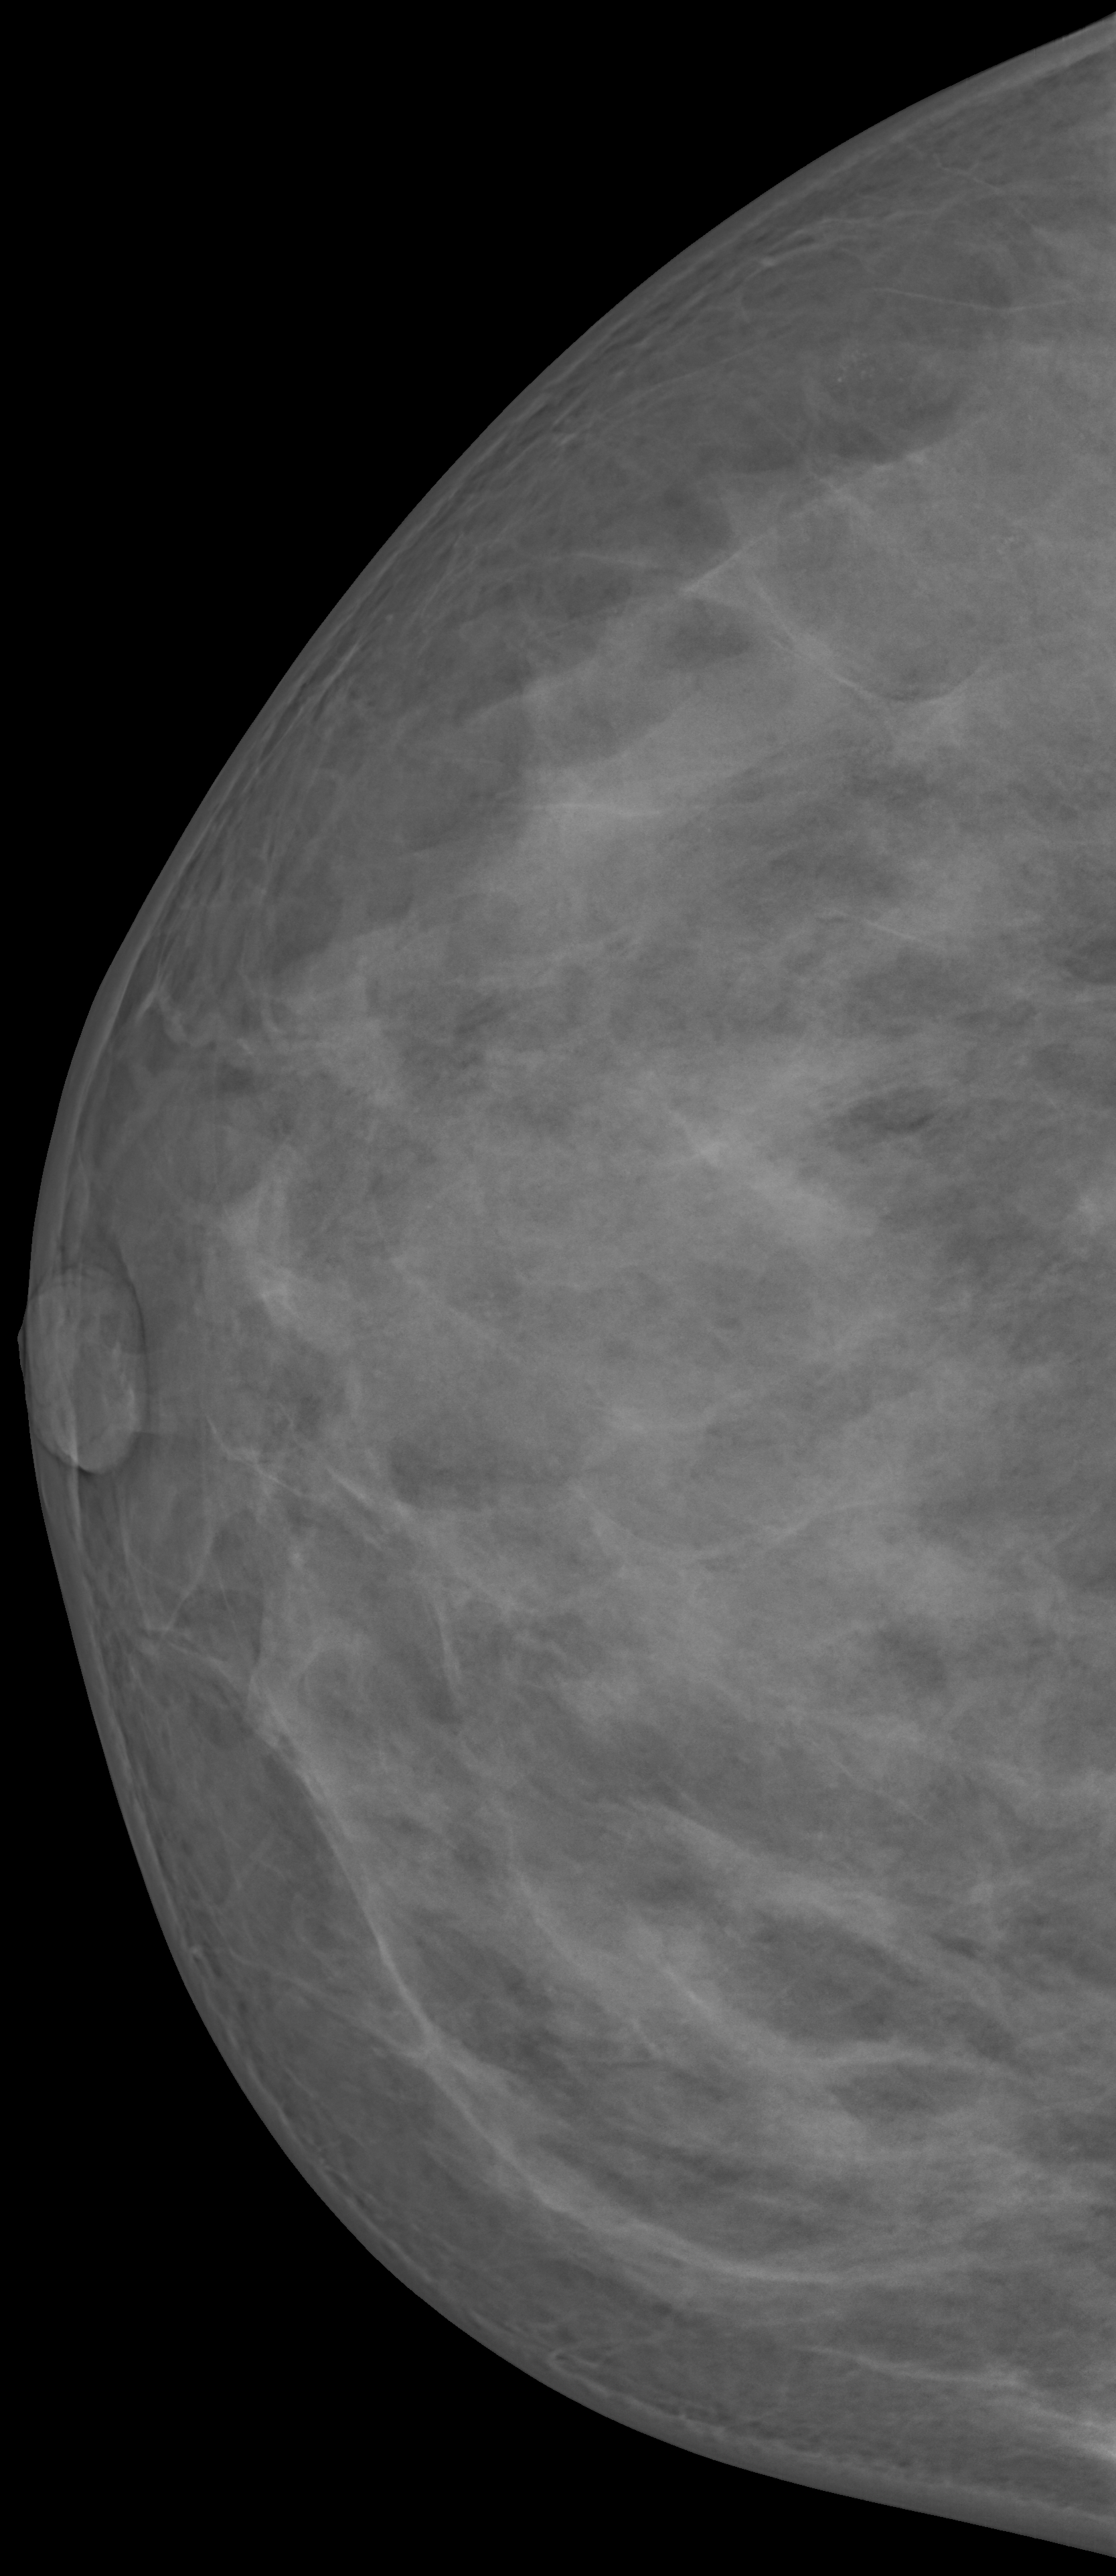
Digital mammography, right breast, craniocaudal (CC) projection.
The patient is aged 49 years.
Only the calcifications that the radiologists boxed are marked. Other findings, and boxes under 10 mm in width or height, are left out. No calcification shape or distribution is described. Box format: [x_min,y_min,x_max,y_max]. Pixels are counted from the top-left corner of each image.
Marked microcalcifications in image 1: [698,375,1116,1103]
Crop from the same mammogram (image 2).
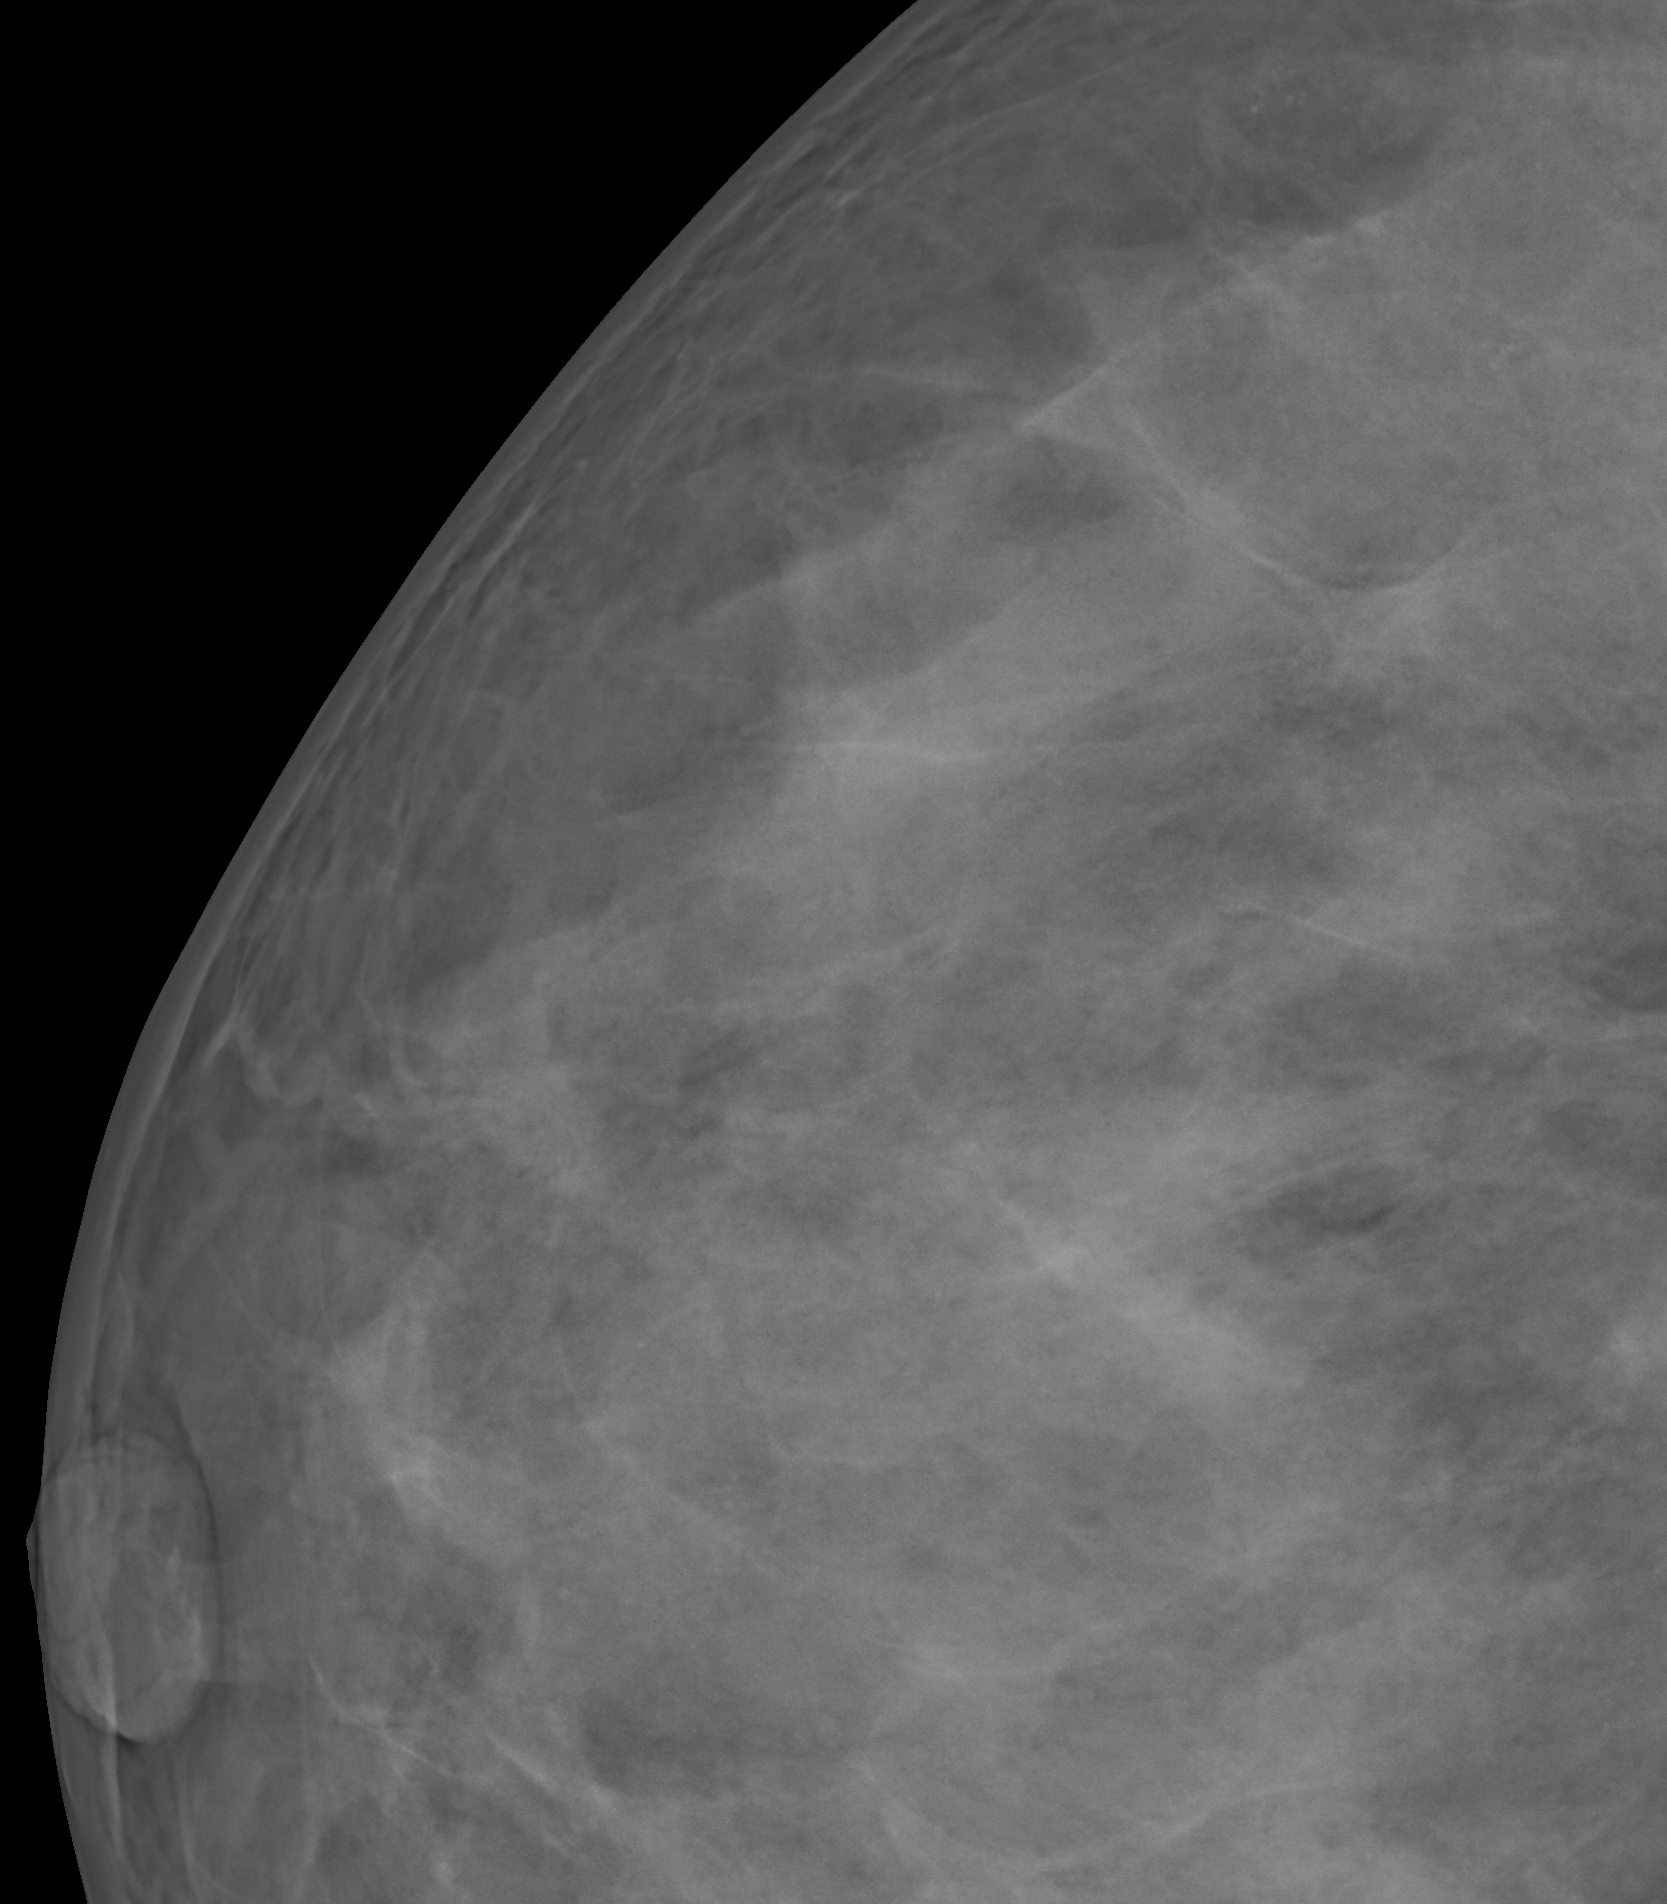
Marked microcalcifications in image 2: [1043,102,1667,1189]